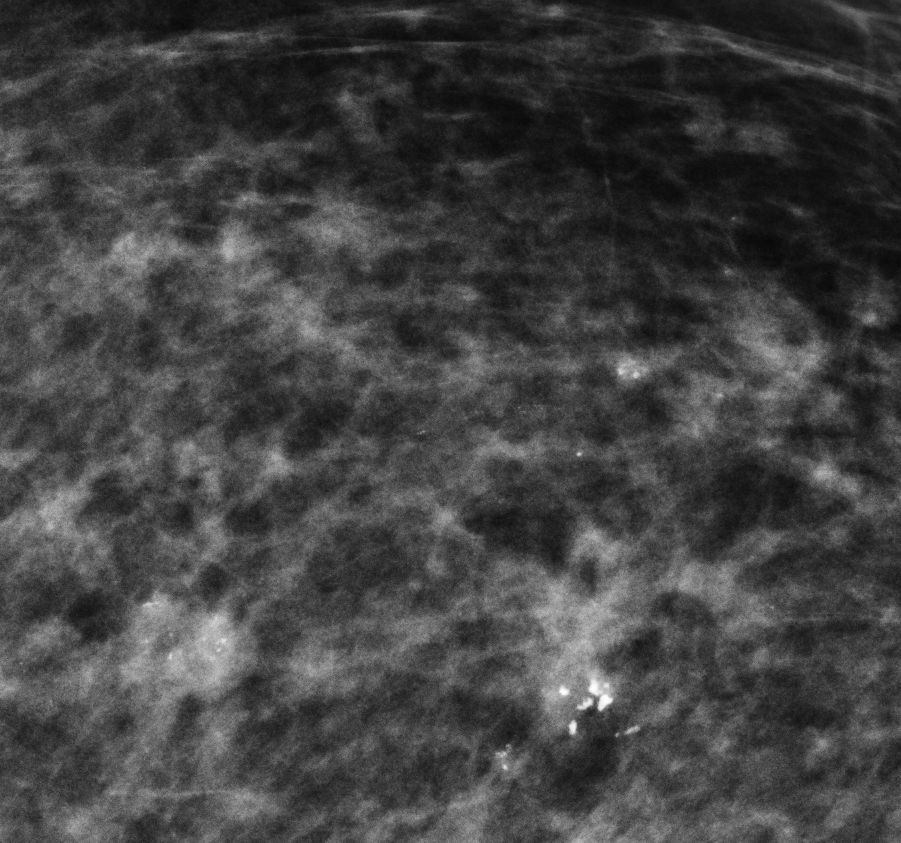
This image is cropped from a mammogram.
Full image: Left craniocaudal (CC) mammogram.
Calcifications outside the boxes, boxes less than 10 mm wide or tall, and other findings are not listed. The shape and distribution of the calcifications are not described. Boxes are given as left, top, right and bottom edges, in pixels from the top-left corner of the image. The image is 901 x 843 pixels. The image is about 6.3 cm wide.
In the image, two boxes mark calcifications, at (left=100, top=572, right=295, bottom=732) and (left=497, top=618, right=667, bottom=768).
The boxes measure about 14 x 11 mm and 12 x 11 mm (width x height).